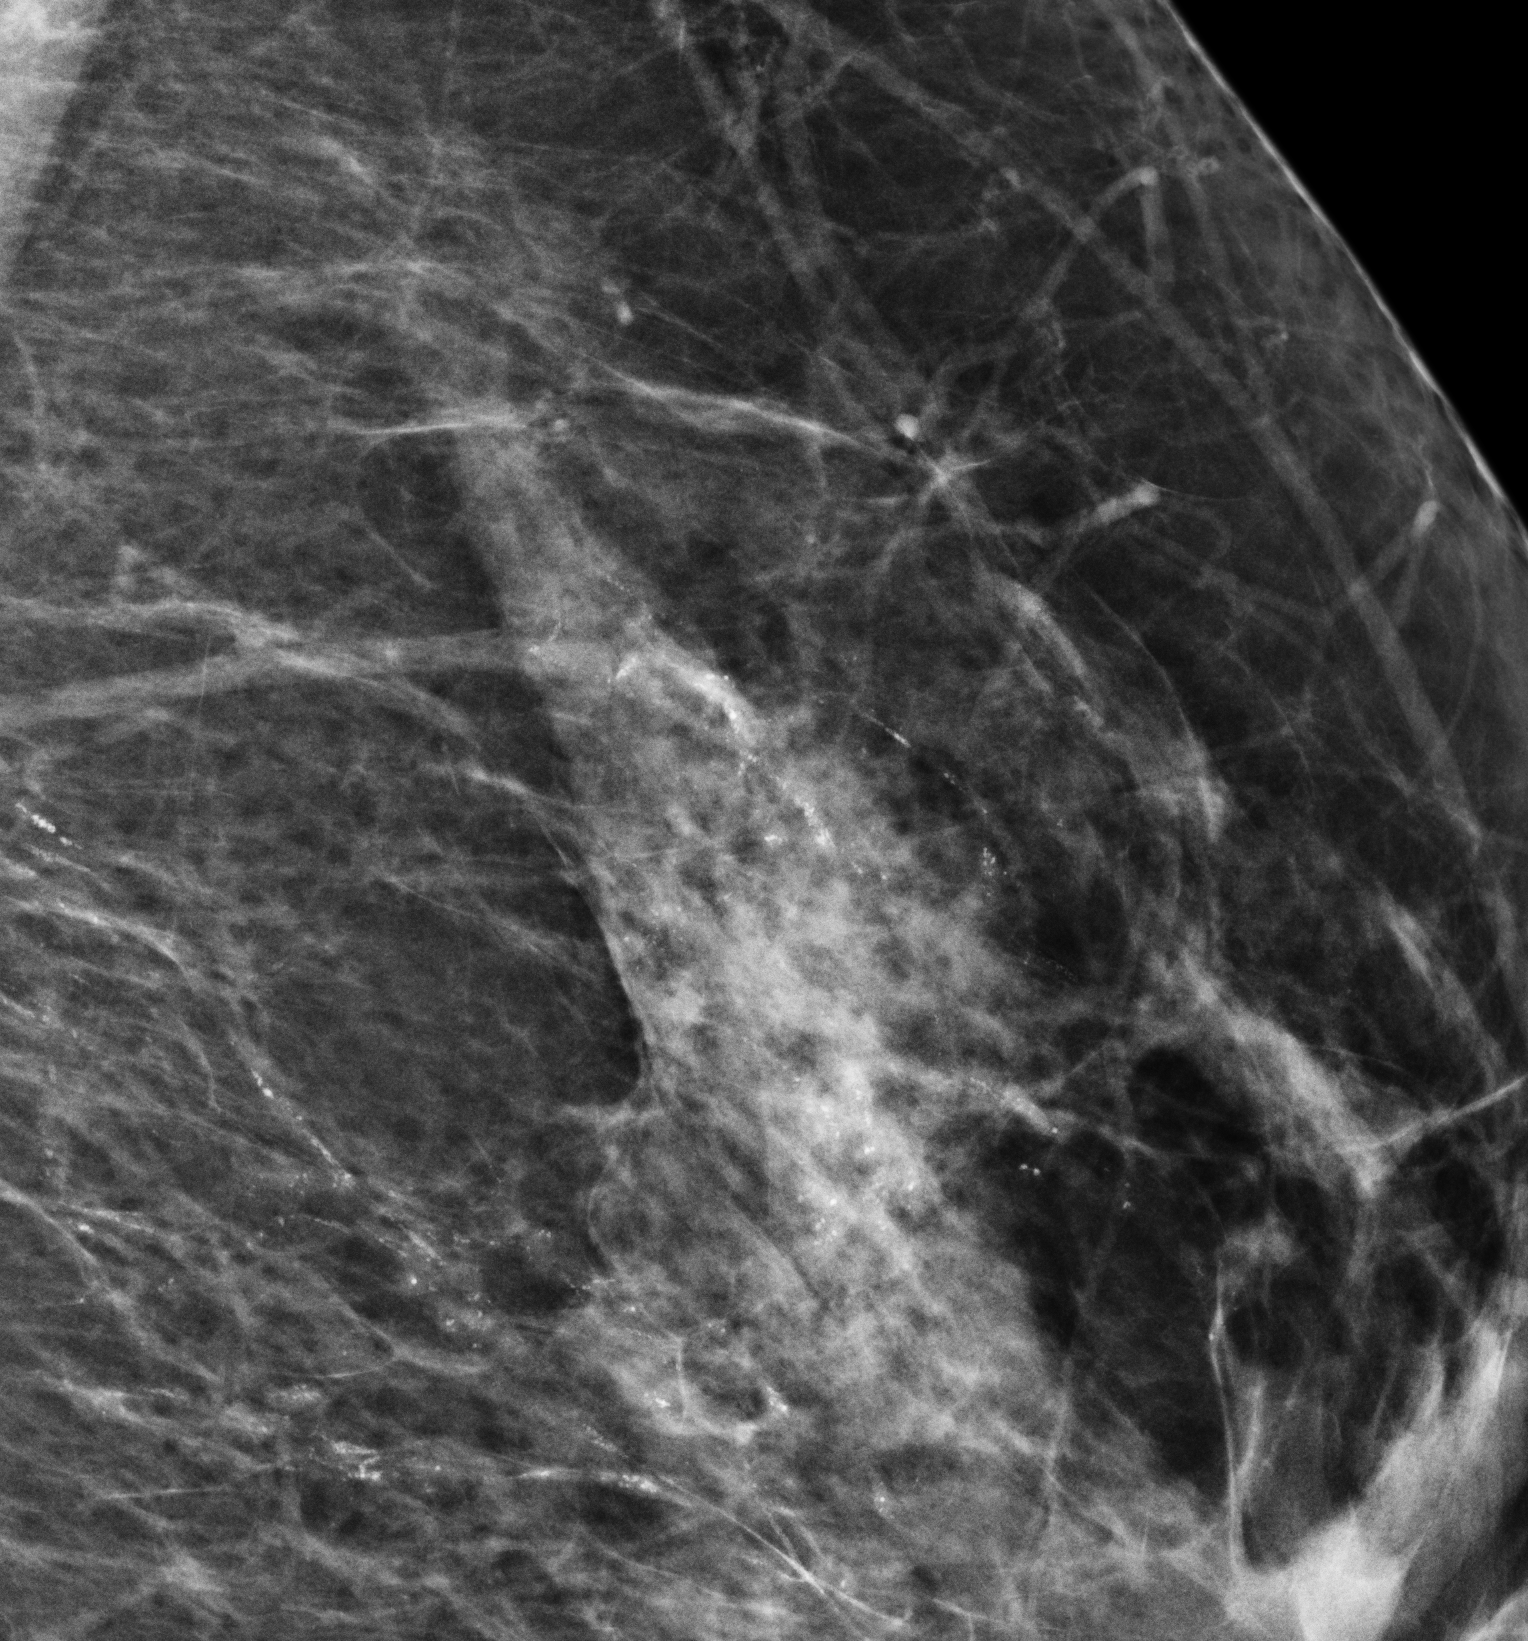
Cropped detail of a digital mammogram.
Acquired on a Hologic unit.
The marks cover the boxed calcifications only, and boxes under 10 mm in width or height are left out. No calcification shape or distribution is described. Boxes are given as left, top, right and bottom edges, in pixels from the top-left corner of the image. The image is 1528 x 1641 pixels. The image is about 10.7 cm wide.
Microcalcifications are marked (one box): (left=605, top=562, right=1005, bottom=1000).
The box measures about 28 x 31 mm (width x height).